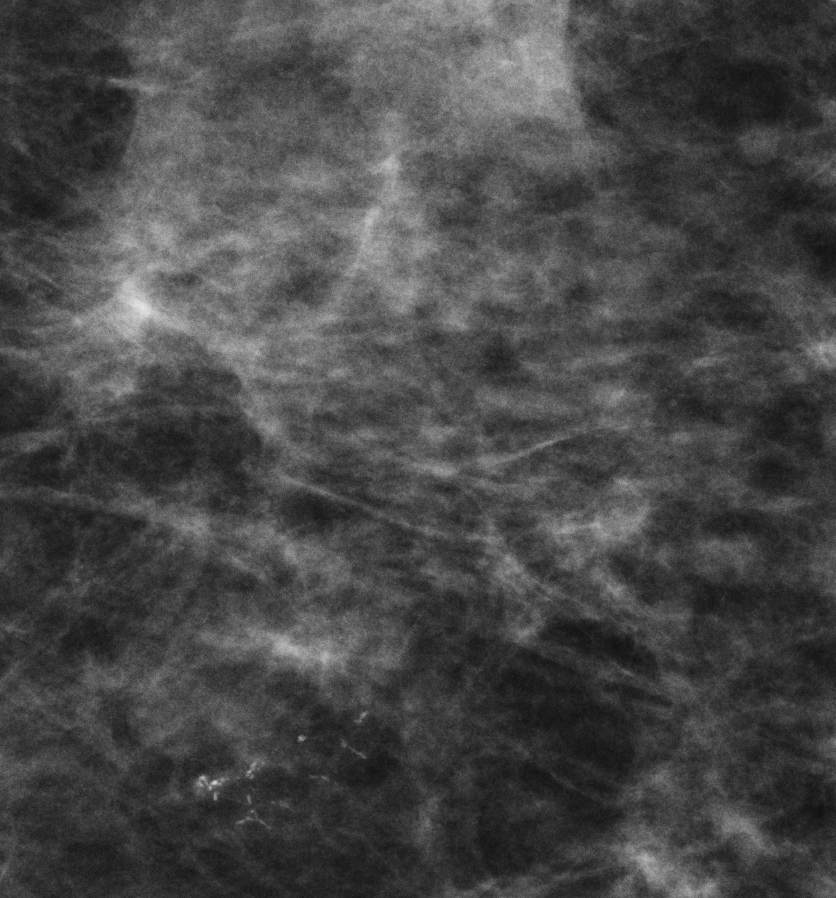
Cropped detail of a digital mammogram.
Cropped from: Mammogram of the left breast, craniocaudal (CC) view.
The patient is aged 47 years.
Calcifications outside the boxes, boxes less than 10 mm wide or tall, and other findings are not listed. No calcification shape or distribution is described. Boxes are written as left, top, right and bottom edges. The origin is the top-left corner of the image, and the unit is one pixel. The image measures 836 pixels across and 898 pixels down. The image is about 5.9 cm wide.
Marked: microcalcifications, at (left=146, top=673, right=403, bottom=864).
The box measures about 18 x 13 mm (width x height).